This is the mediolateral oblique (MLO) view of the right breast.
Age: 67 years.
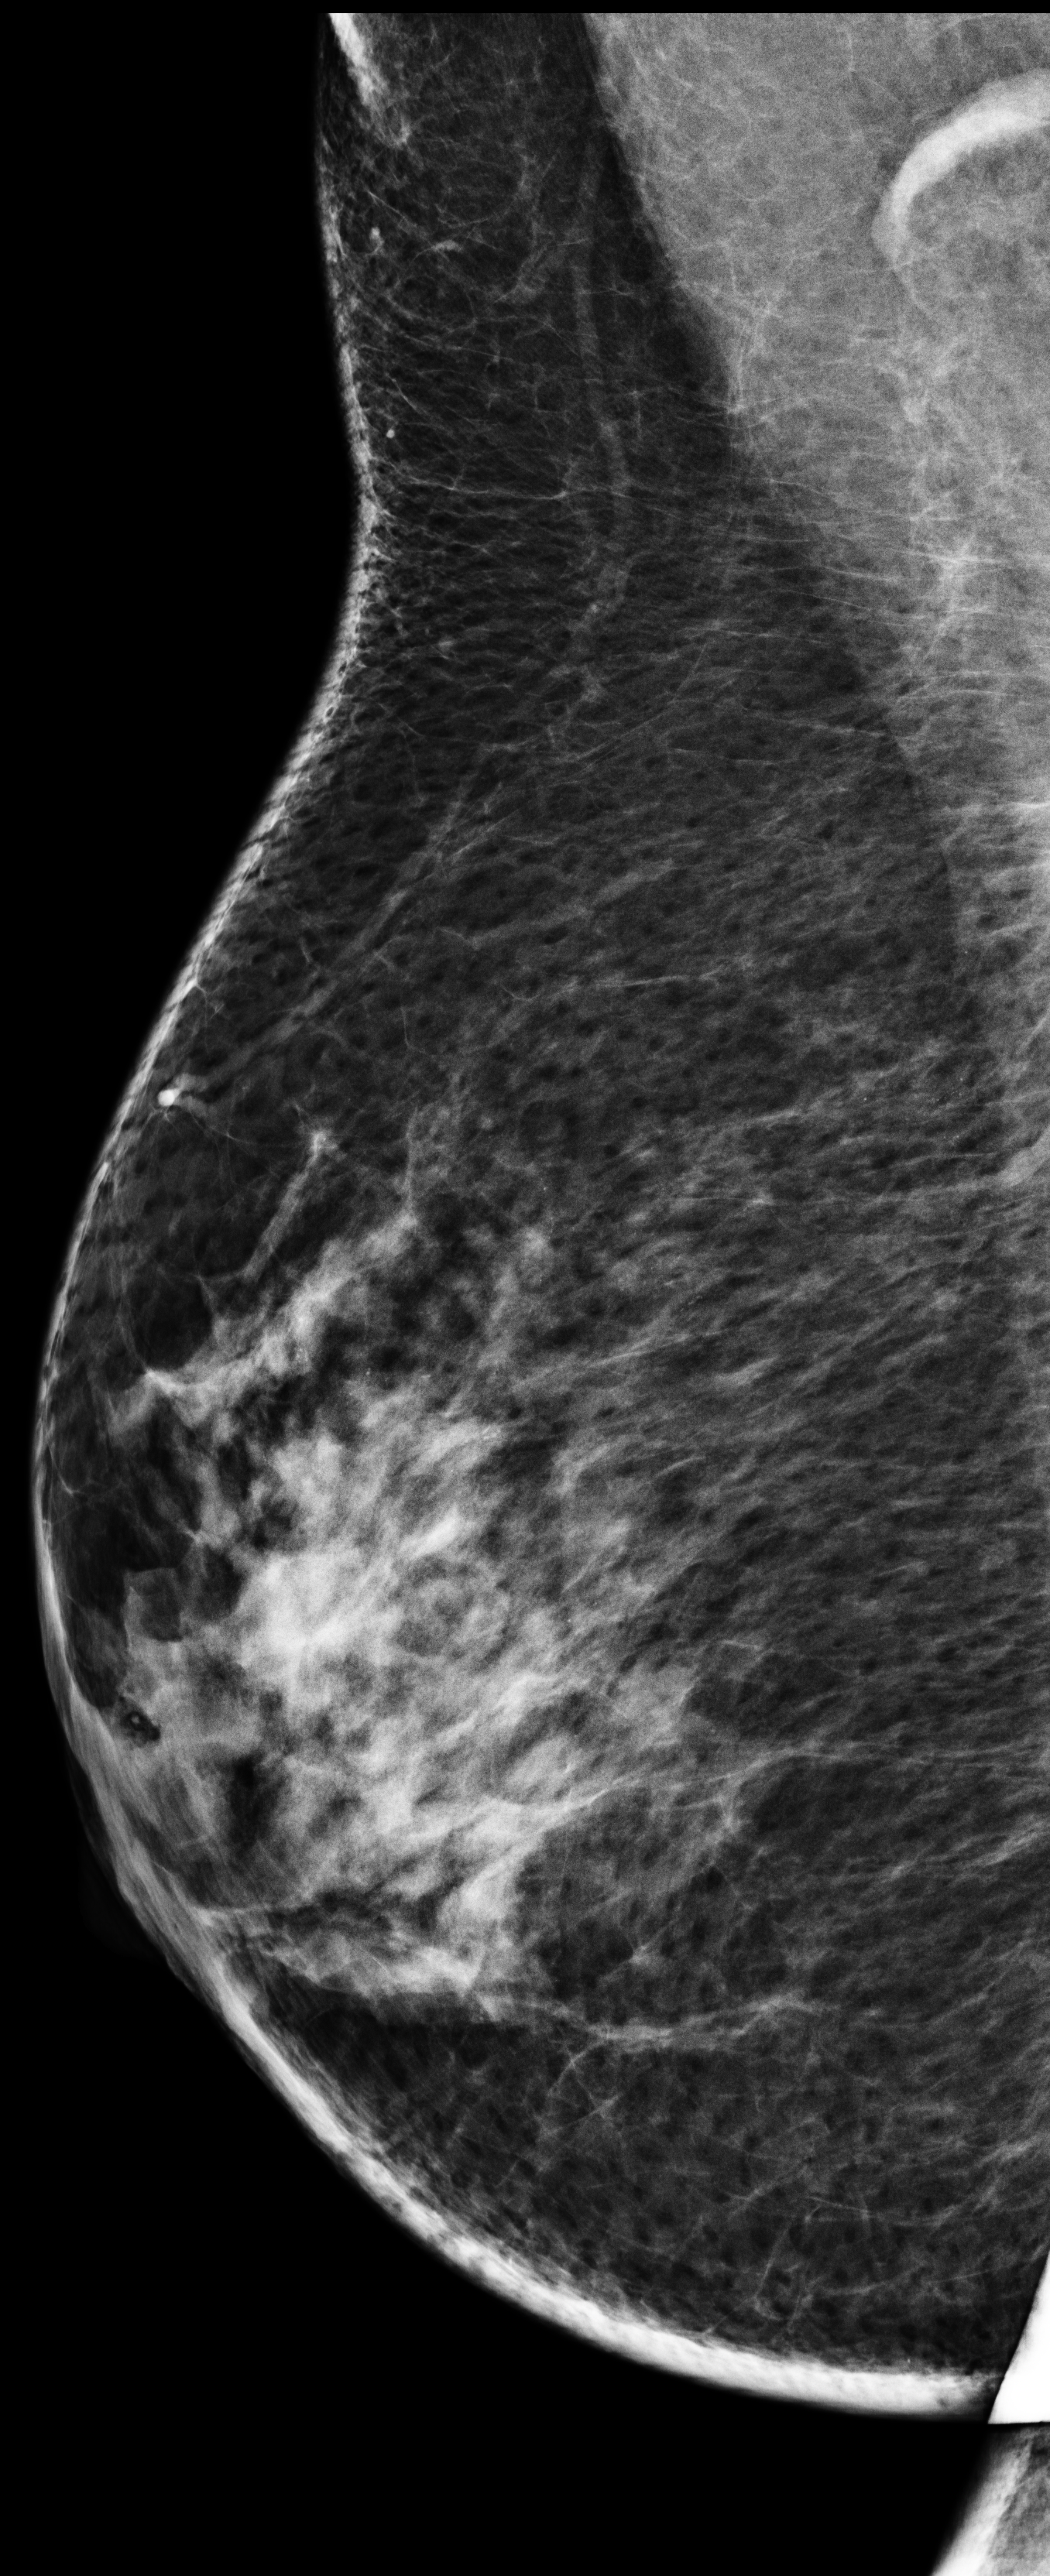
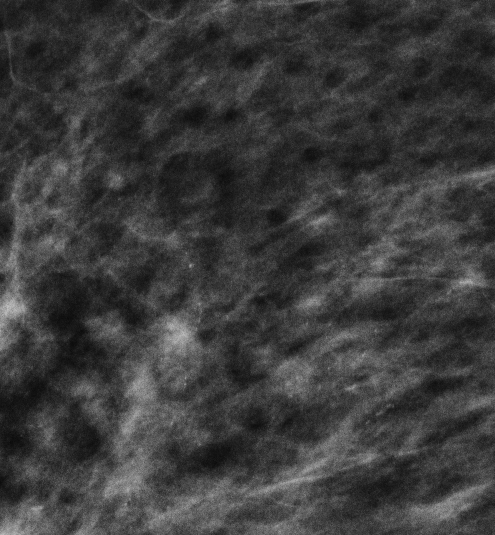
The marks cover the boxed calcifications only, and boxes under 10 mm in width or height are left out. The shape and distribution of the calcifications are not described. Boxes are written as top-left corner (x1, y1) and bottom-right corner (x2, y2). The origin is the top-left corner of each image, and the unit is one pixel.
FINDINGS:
Microcalcifications are marked in image 1 (one box): {"x1": 492, "y1": 1213, "x2": 719, "y2": 1326}.
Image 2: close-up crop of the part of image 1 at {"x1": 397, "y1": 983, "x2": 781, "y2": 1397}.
Microcalcifications are marked in image 2 (one box): {"x1": 123, "y1": 297, "x2": 416, "y2": 443}.